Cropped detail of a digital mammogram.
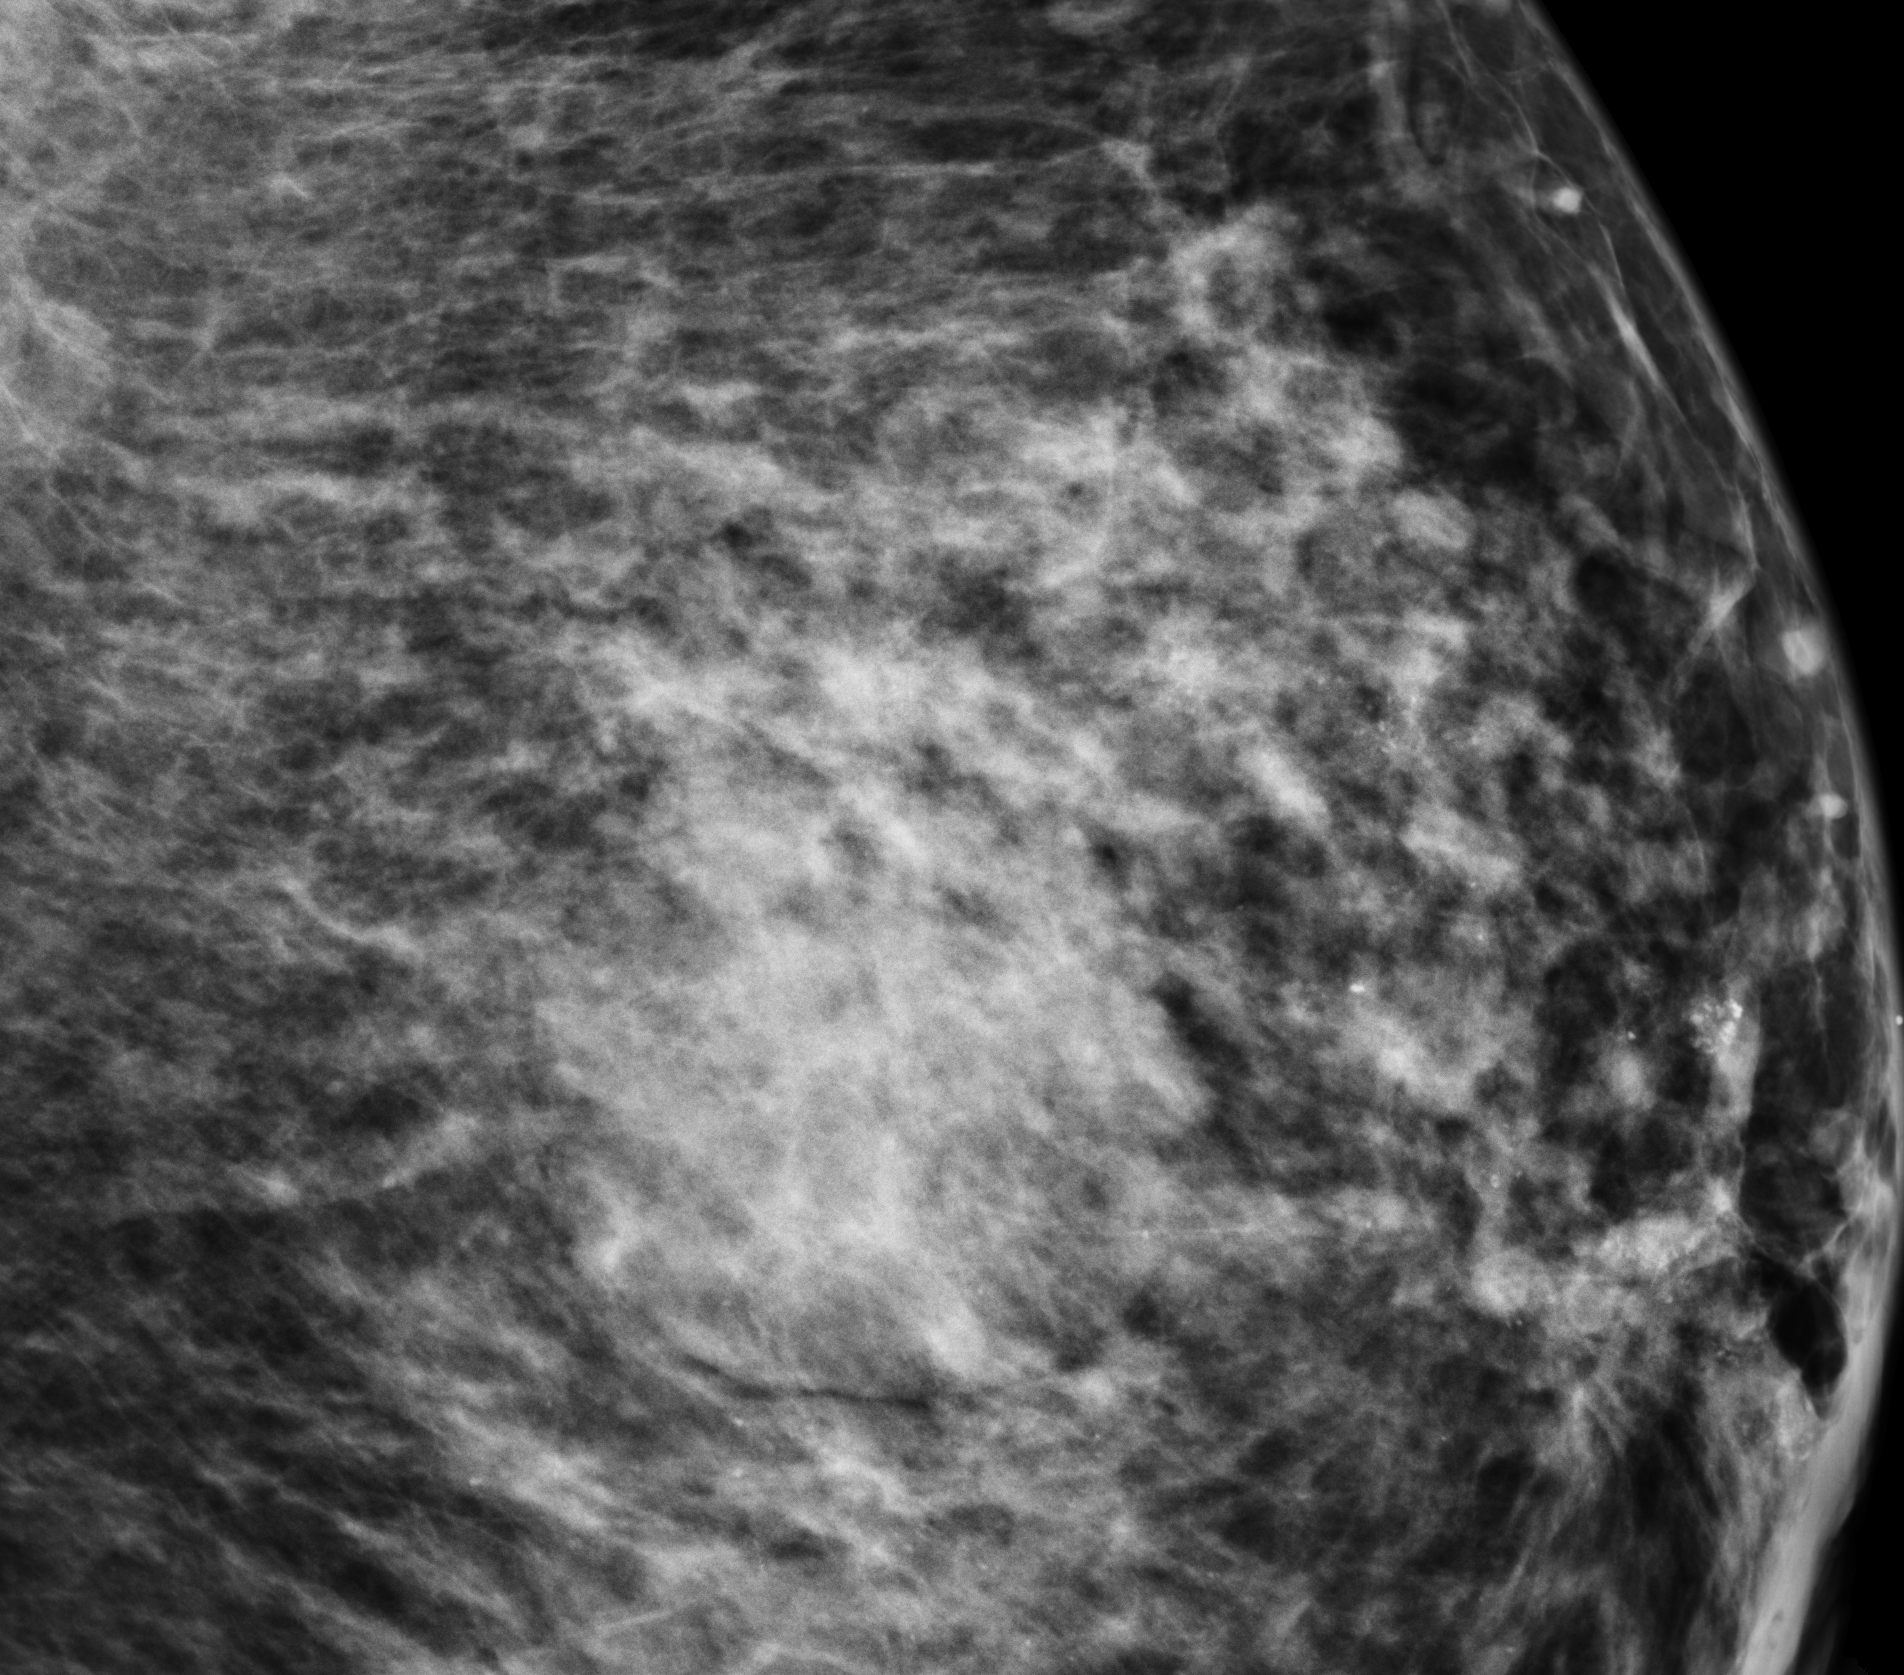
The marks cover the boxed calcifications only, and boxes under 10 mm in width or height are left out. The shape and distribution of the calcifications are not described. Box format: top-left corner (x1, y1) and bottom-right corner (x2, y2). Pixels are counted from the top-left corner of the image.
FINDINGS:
In the image, two boxes mark microcalcifications, at {"x1": 1018, "y1": 481, "x2": 1519, "y2": 808} and {"x1": 1296, "y1": 997, "x2": 1901, "y2": 1542}.